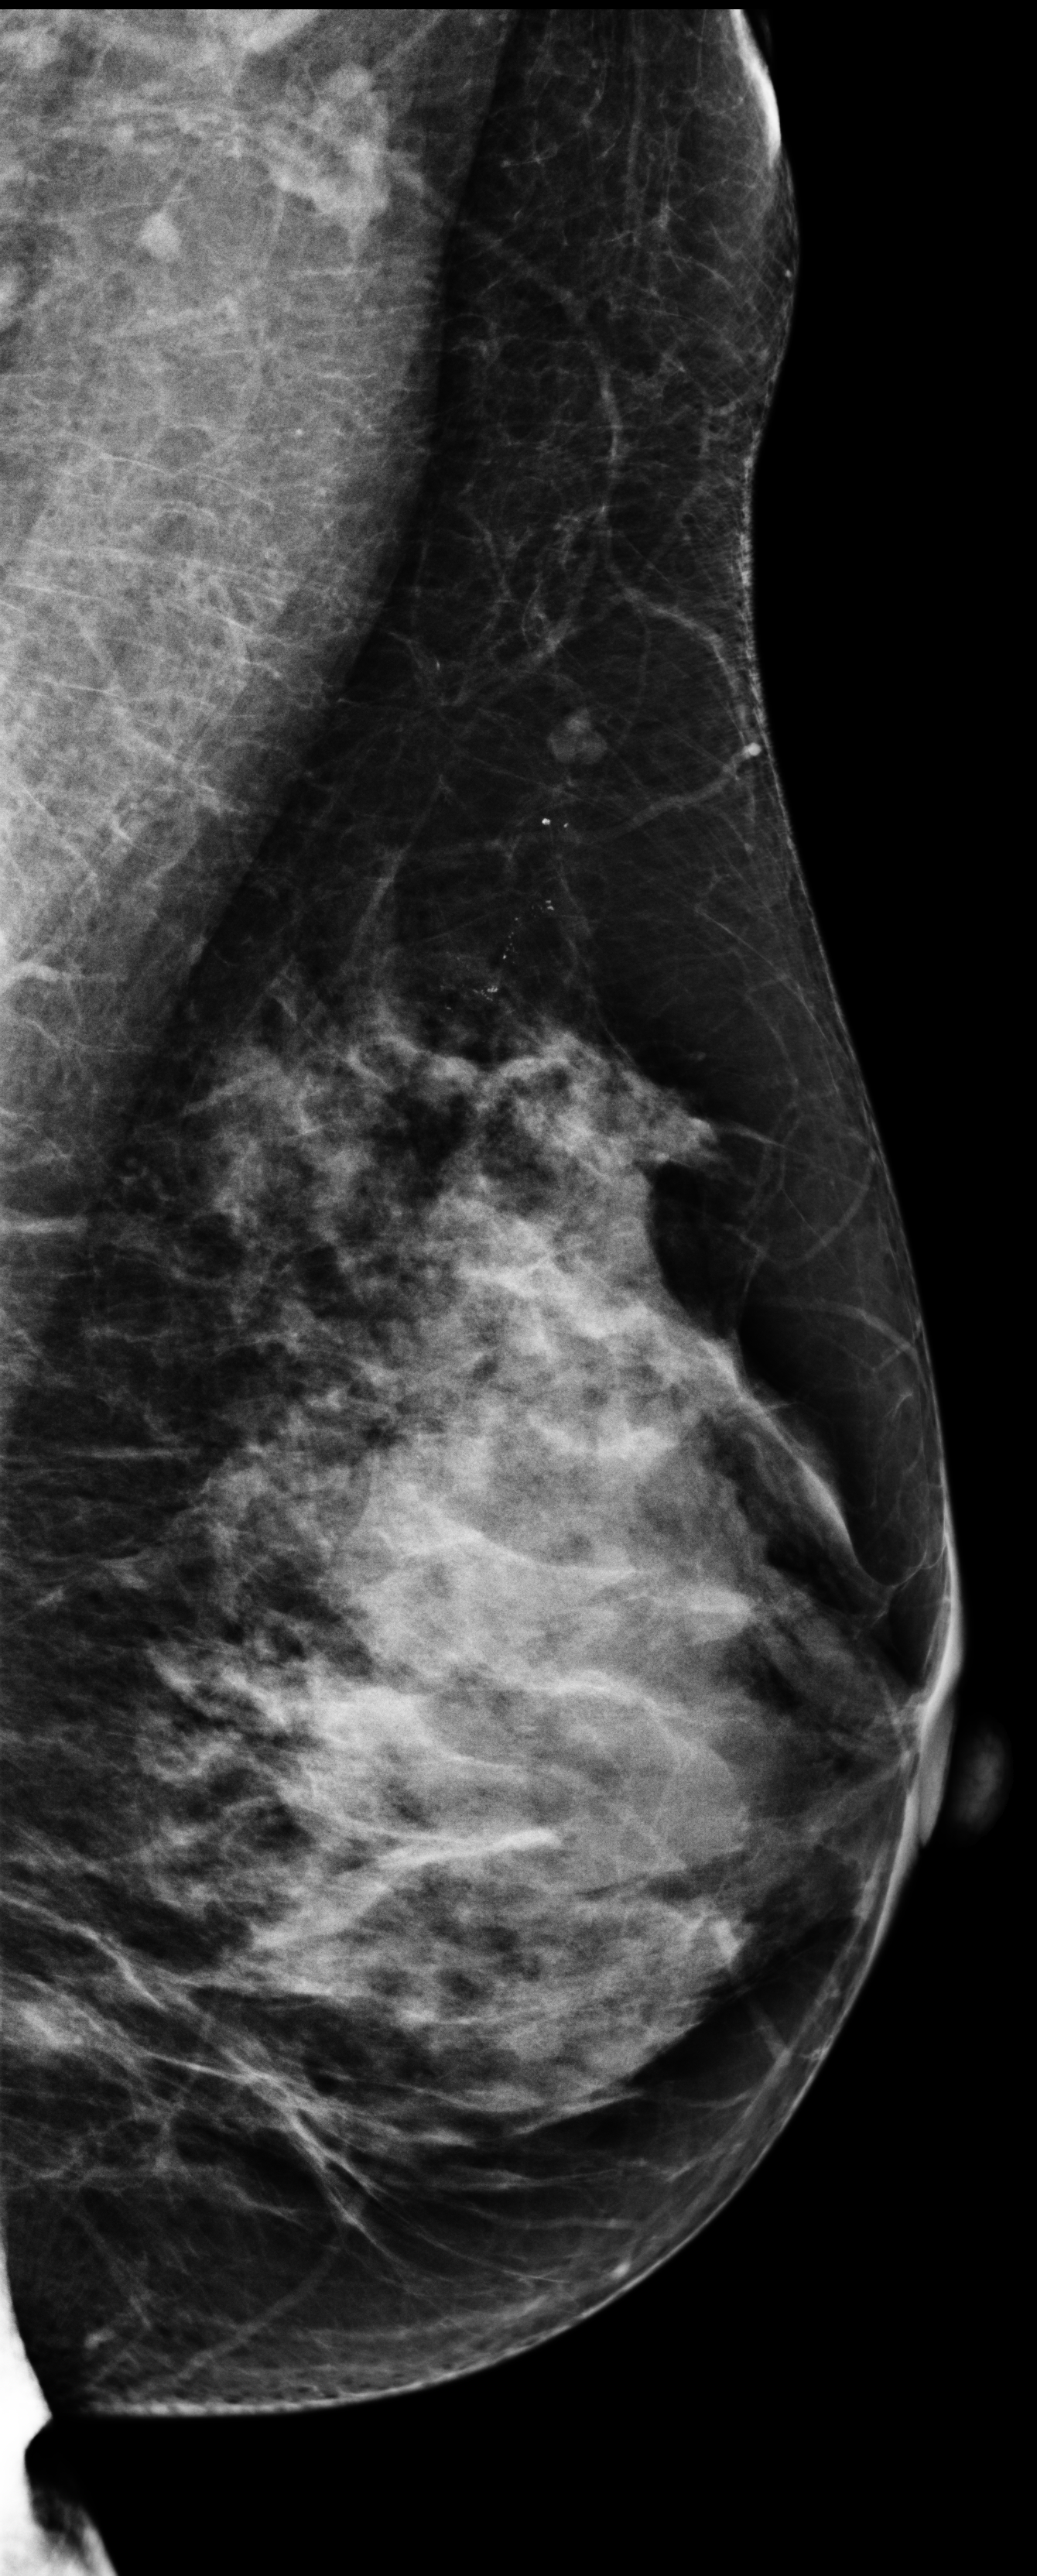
MLO view, left breast, digital mammogram.
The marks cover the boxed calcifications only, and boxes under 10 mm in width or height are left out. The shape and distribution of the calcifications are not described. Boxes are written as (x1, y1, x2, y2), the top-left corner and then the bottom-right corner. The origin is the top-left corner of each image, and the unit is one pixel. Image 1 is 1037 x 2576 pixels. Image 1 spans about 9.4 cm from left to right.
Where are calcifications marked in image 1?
In image 1, one box marks microcalcifications, at (423, 783, 595, 1050).
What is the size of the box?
Size of the box: about 16 x 24 mm (width x height).
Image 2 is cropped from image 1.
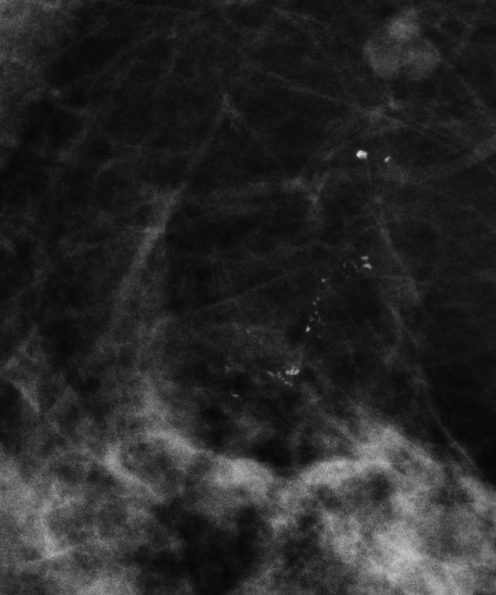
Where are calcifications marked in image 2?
Within this crop (image 2) the box around the marked calcifications lies at (203, 104, 425, 449).